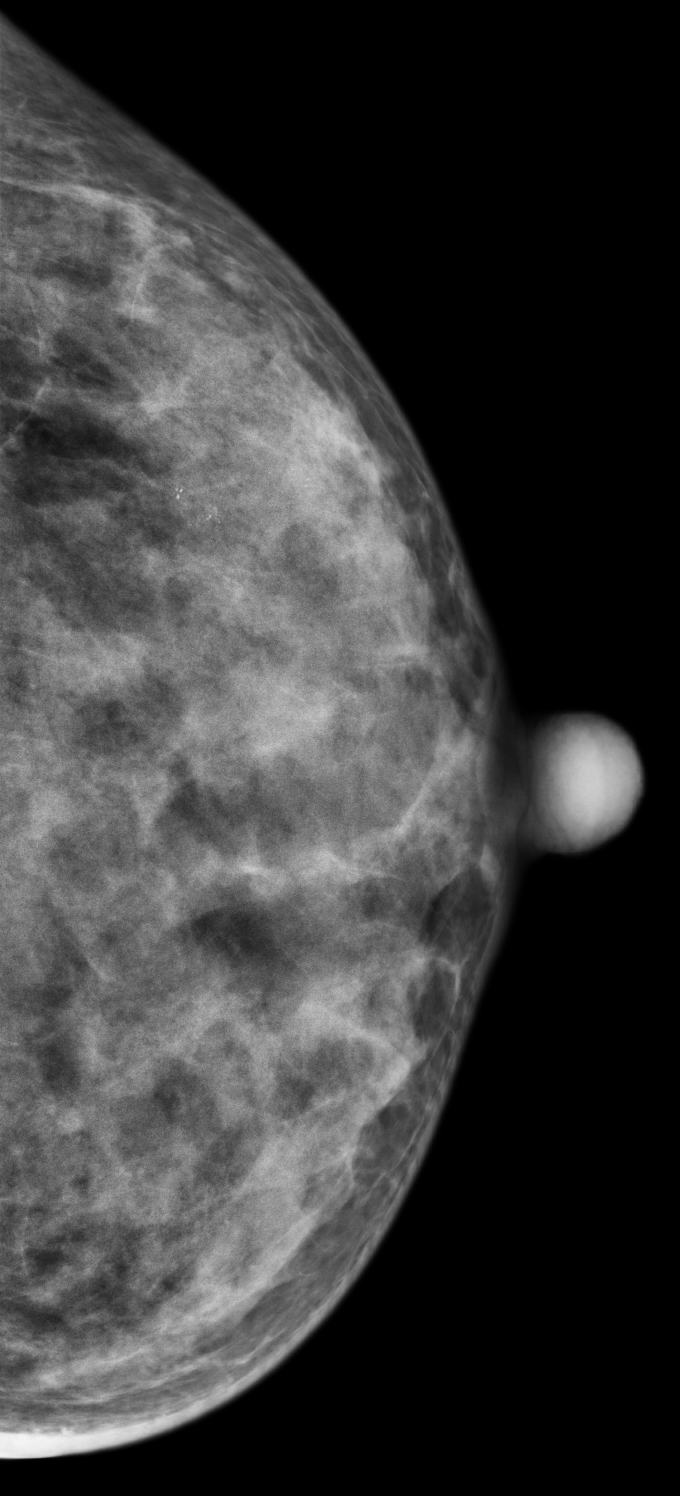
Examination: mammography. Left breast, craniocaudal (CC) view.
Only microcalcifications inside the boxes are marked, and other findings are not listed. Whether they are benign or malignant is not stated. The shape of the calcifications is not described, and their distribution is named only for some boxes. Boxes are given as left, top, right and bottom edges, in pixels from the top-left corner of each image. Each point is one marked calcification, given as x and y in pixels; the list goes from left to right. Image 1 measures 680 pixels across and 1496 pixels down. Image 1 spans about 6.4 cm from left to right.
In image 1, one box marks microcalcifications, at {"left": 136, "top": 451, "right": 235, "bottom": 537}.
The box measures about 9 x 8 mm (width x height).
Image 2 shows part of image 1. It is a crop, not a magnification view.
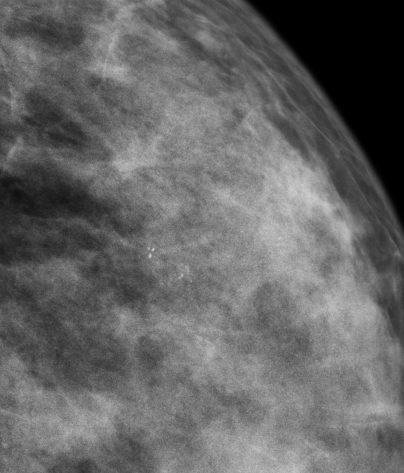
In image 2, the box around the marked calcifications lies at {"left": 108, "top": 210, "right": 207, "bottom": 296}.
5 individual microcalcifications are marked in image 2: {"x": 148, "y": 248}, {"x": 150, "y": 255}, {"x": 153, "y": 249}, {"x": 181, "y": 275}, {"x": 191, "y": 280}.